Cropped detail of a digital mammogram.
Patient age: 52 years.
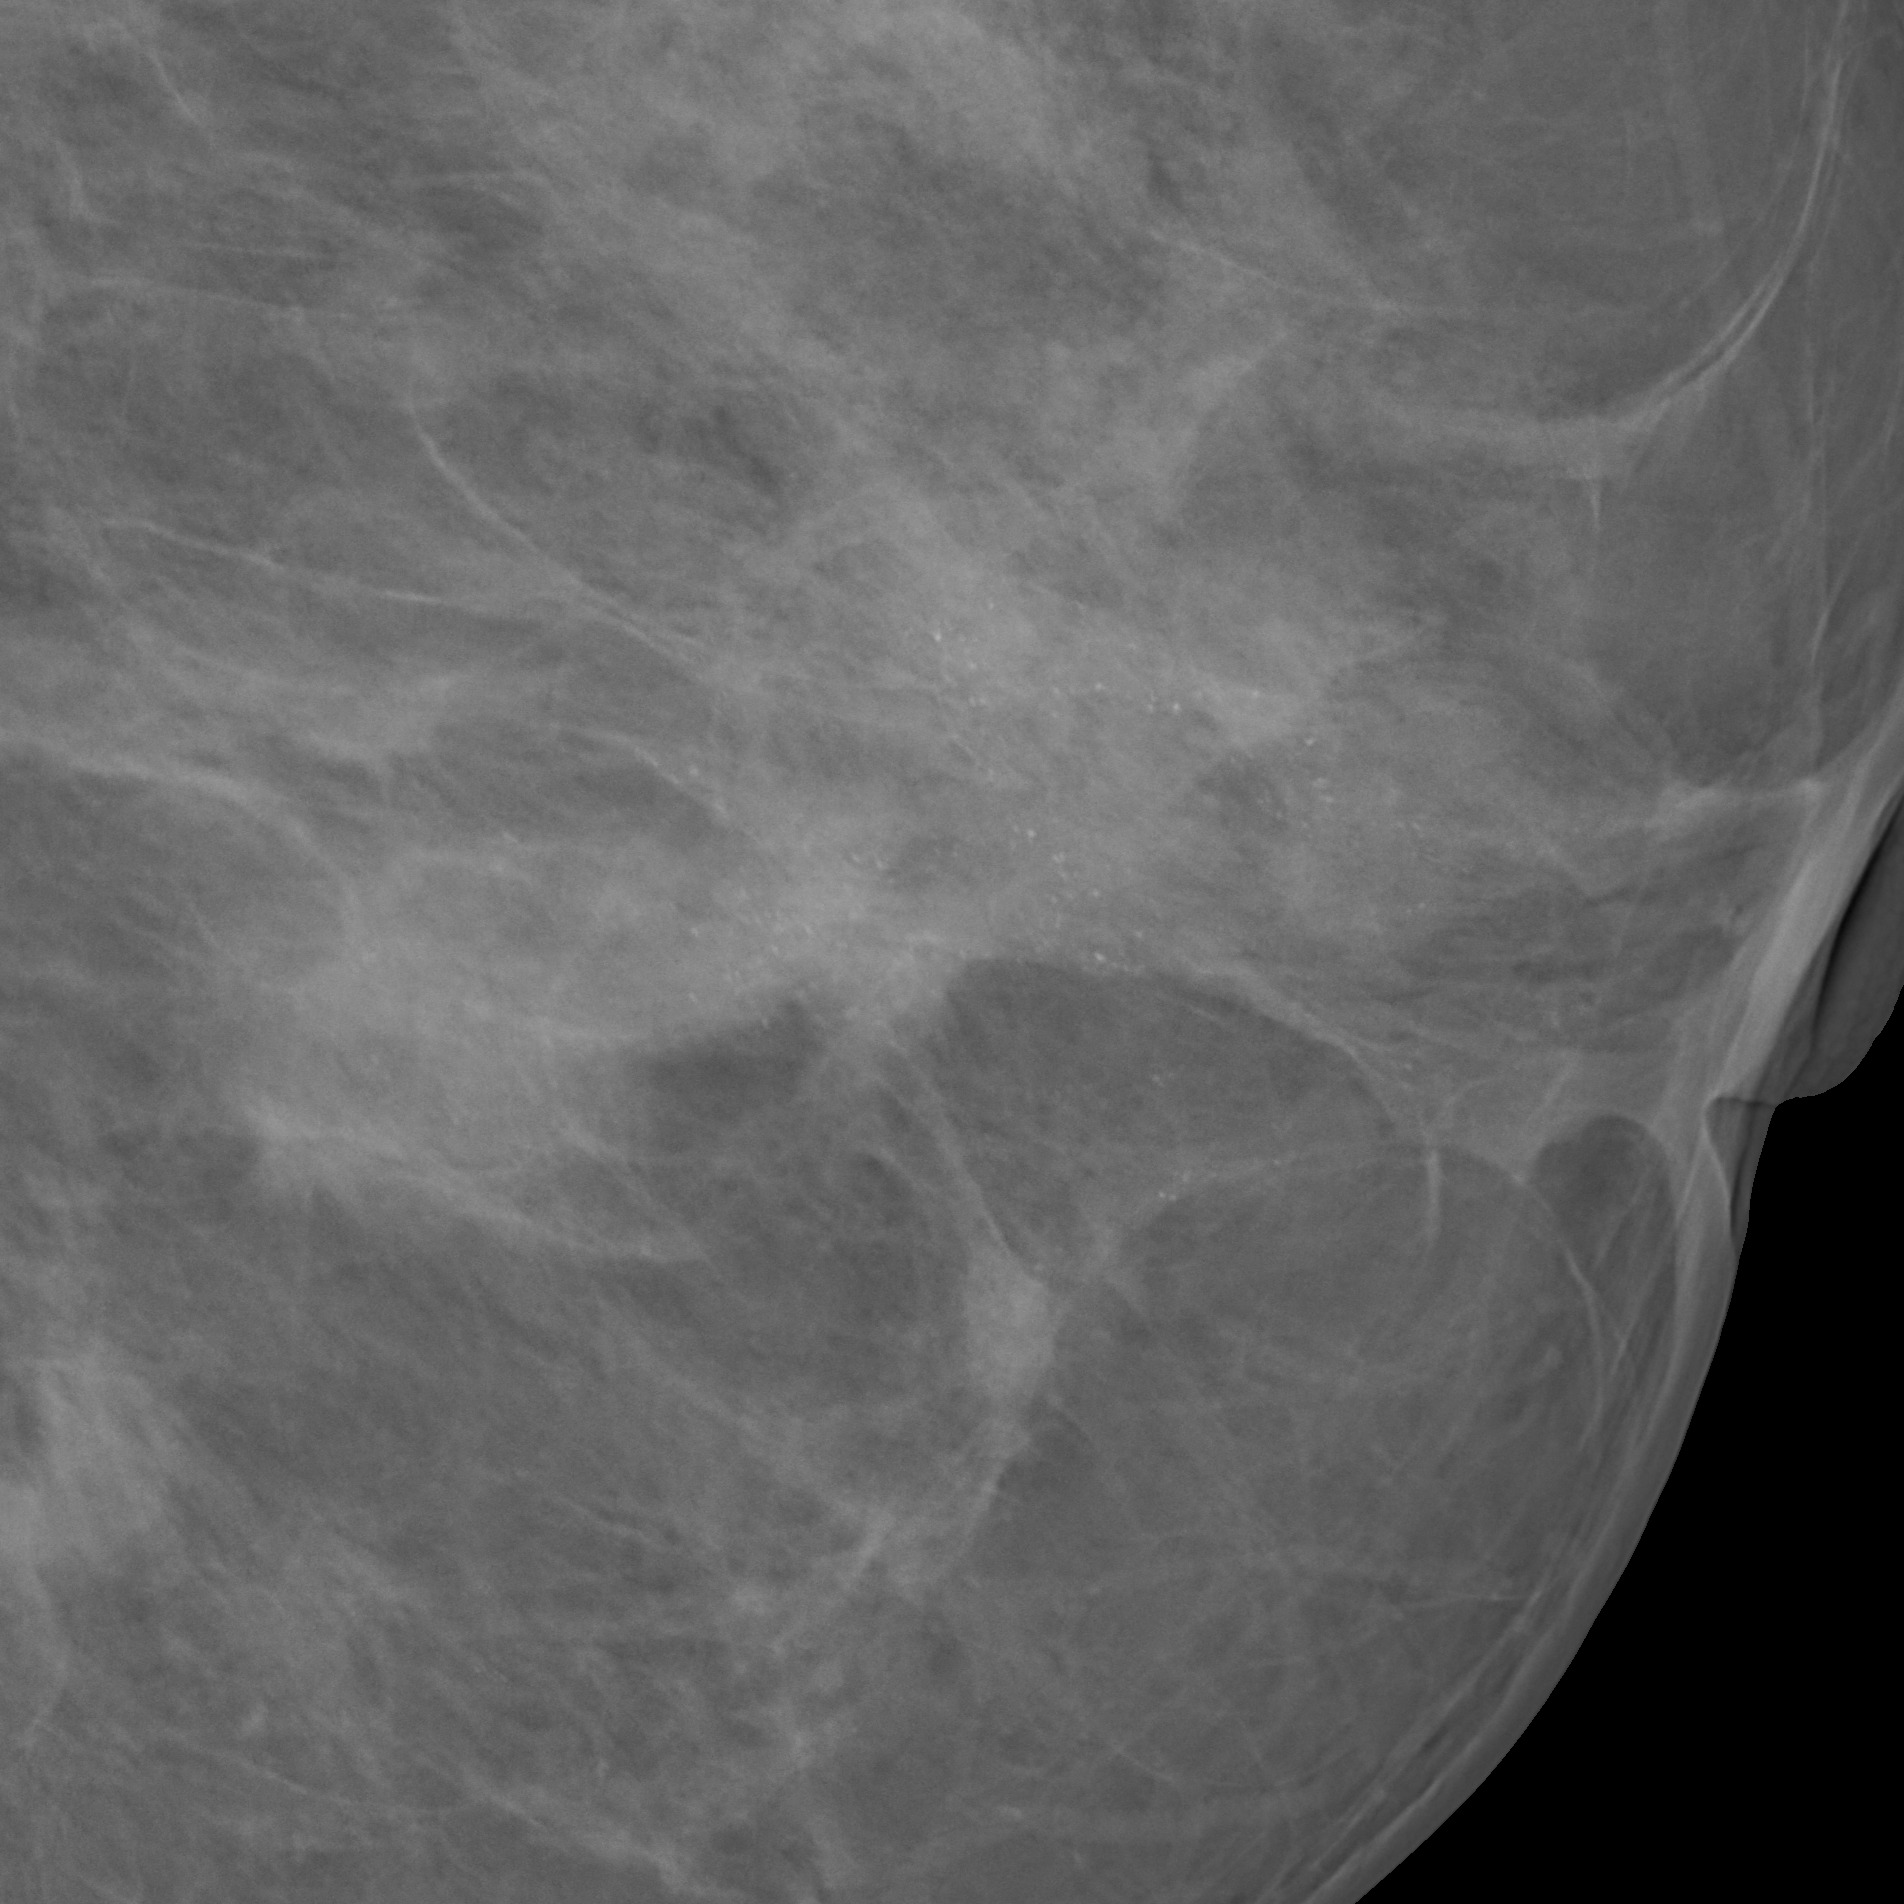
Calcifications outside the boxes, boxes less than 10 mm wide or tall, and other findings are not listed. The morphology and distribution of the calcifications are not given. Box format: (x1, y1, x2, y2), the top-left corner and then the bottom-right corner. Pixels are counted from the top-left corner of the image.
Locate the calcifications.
Calcifications are marked (one box): (621, 581, 1420, 1041).